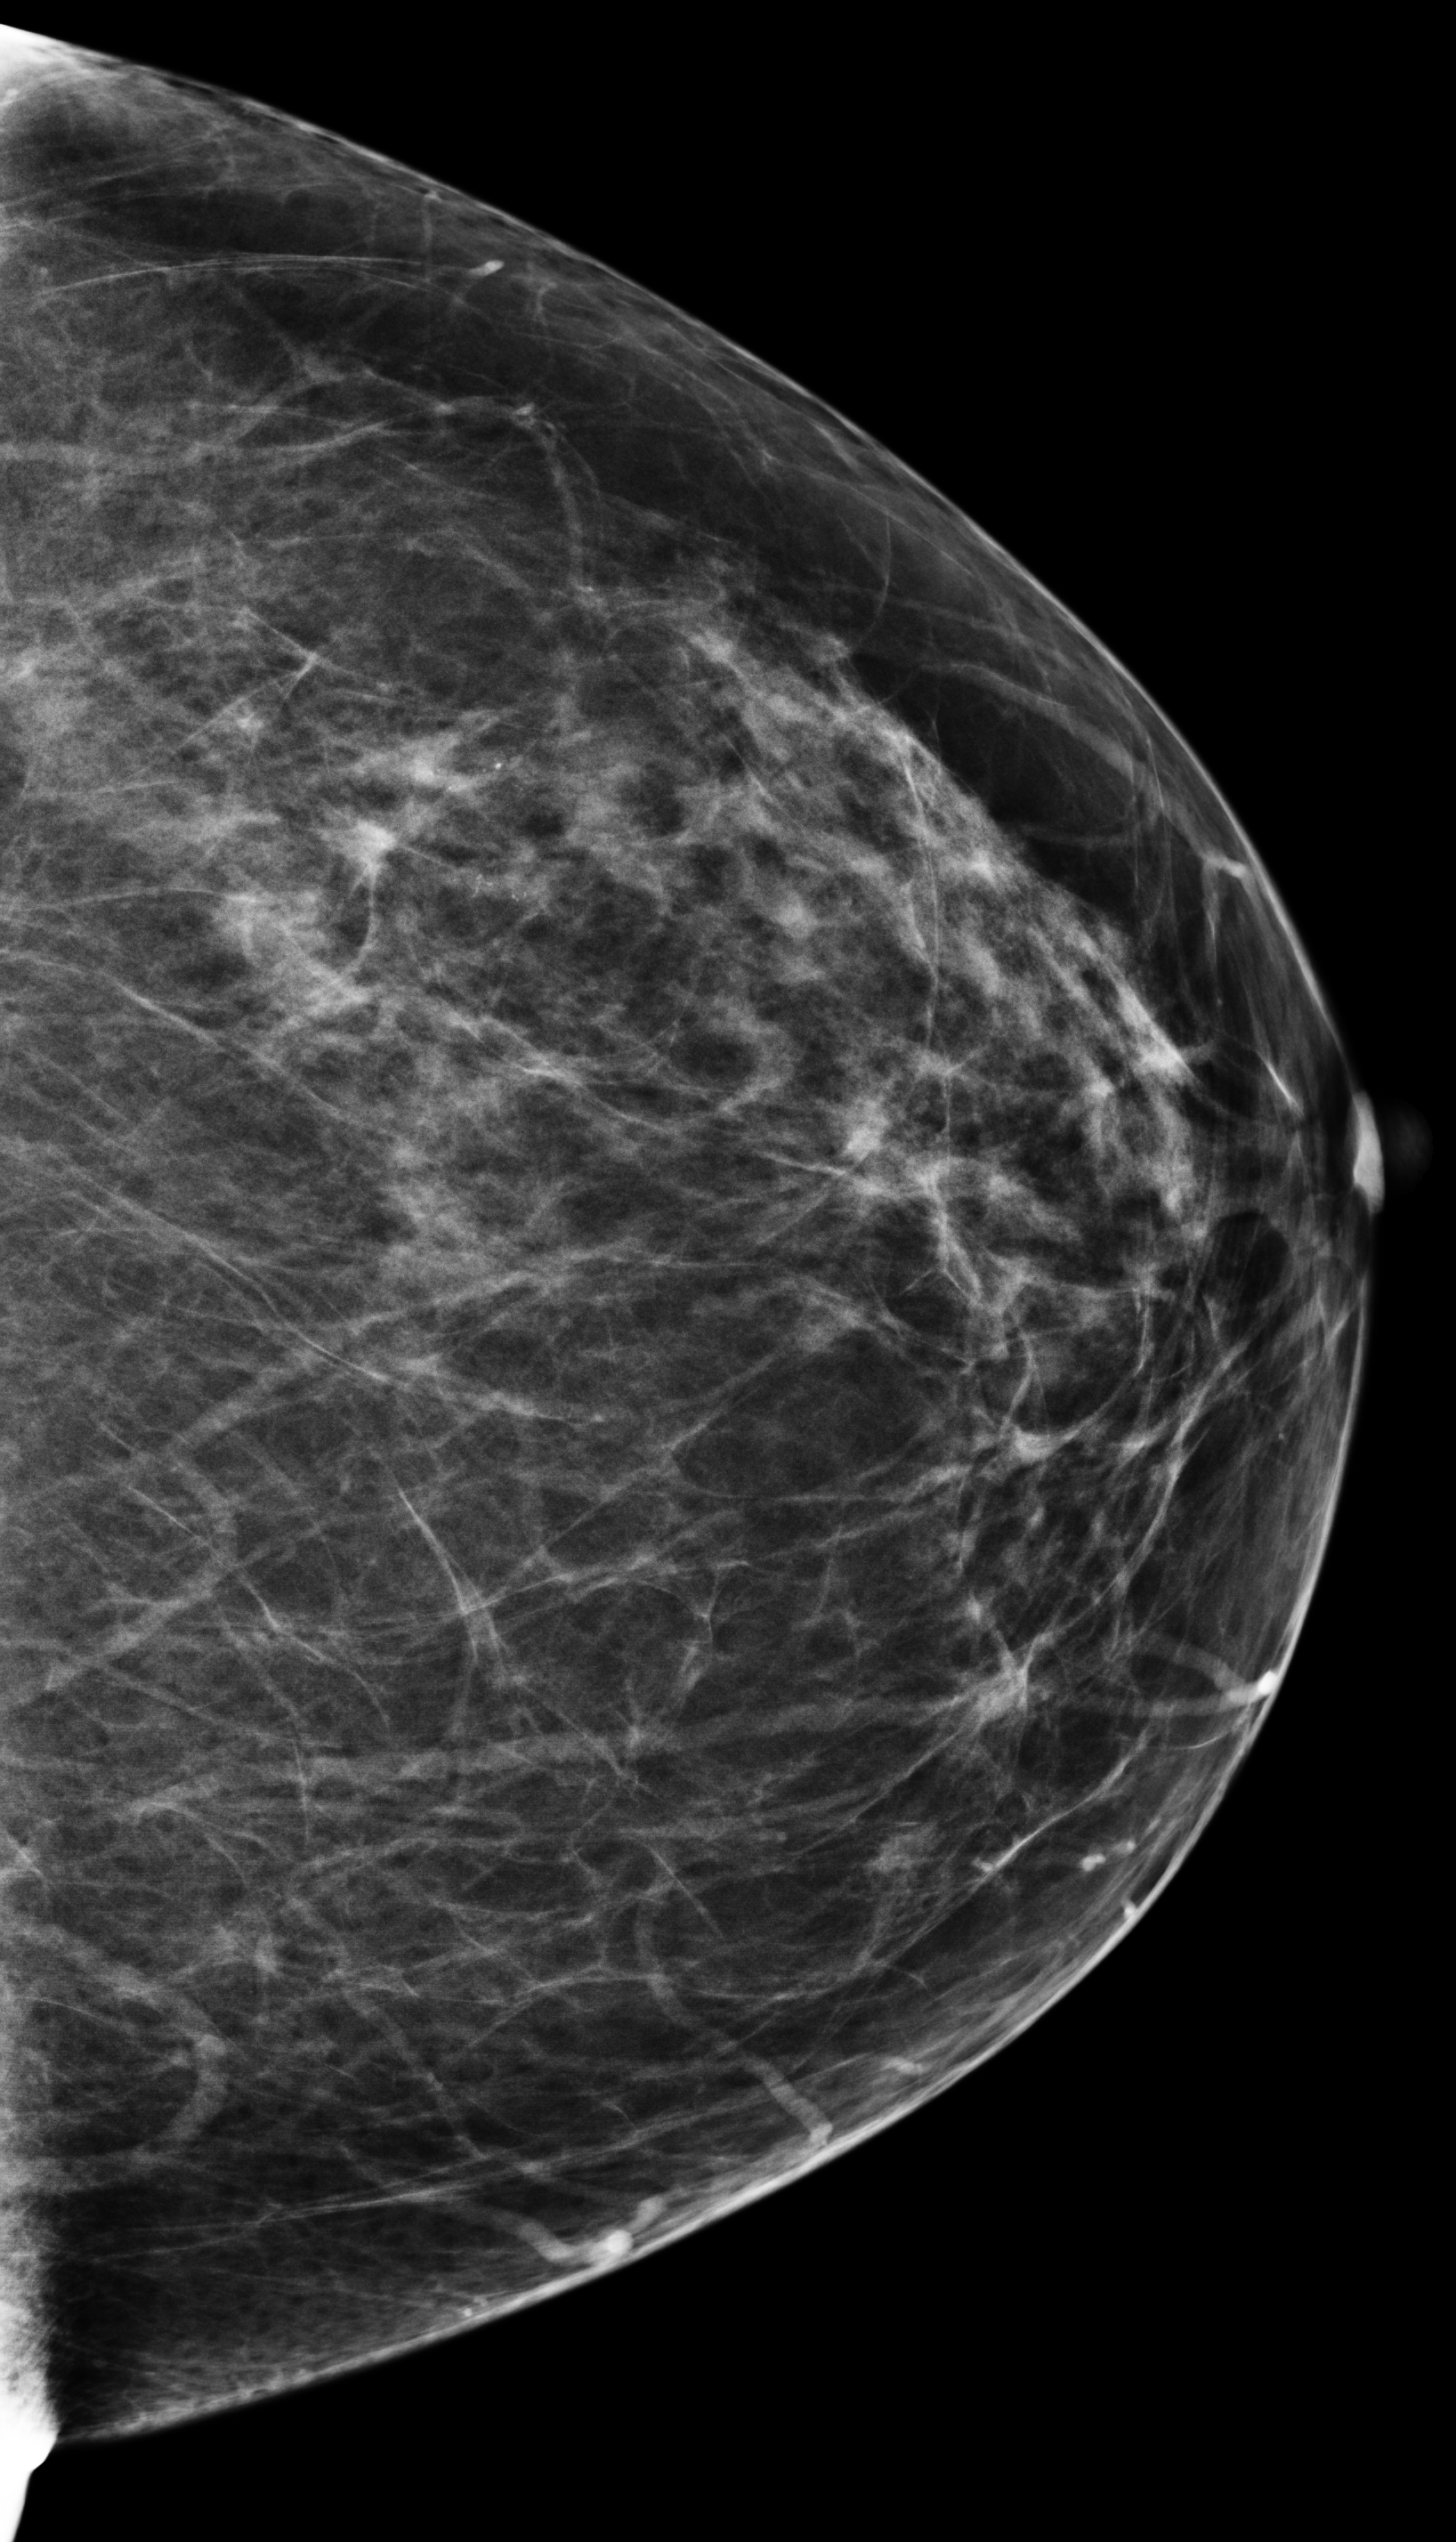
Digital mammography, left breast, craniocaudal (CC) projection.
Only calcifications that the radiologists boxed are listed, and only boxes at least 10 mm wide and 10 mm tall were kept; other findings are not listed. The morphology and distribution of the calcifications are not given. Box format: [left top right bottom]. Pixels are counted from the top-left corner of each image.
Marked in image 1: microcalcifications, at [414 740 574 918].
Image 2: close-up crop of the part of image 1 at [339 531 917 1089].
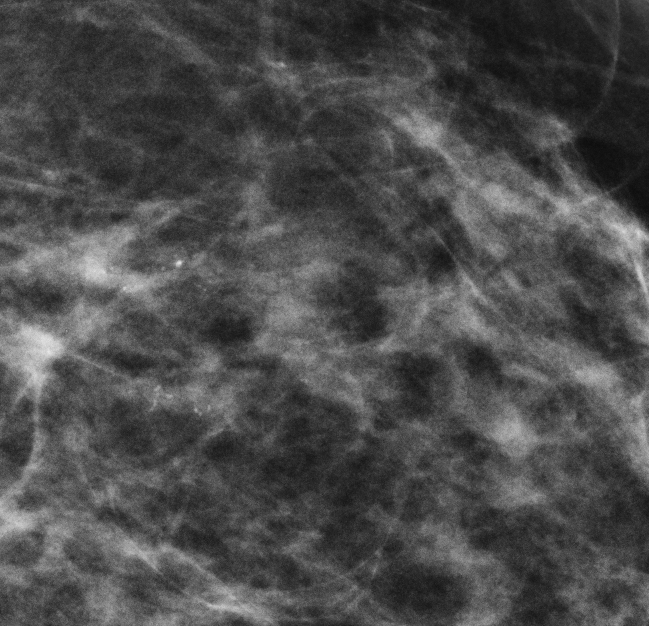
Within this crop (image 2) the box around the marked calcifications lies at [84 234 264 434].